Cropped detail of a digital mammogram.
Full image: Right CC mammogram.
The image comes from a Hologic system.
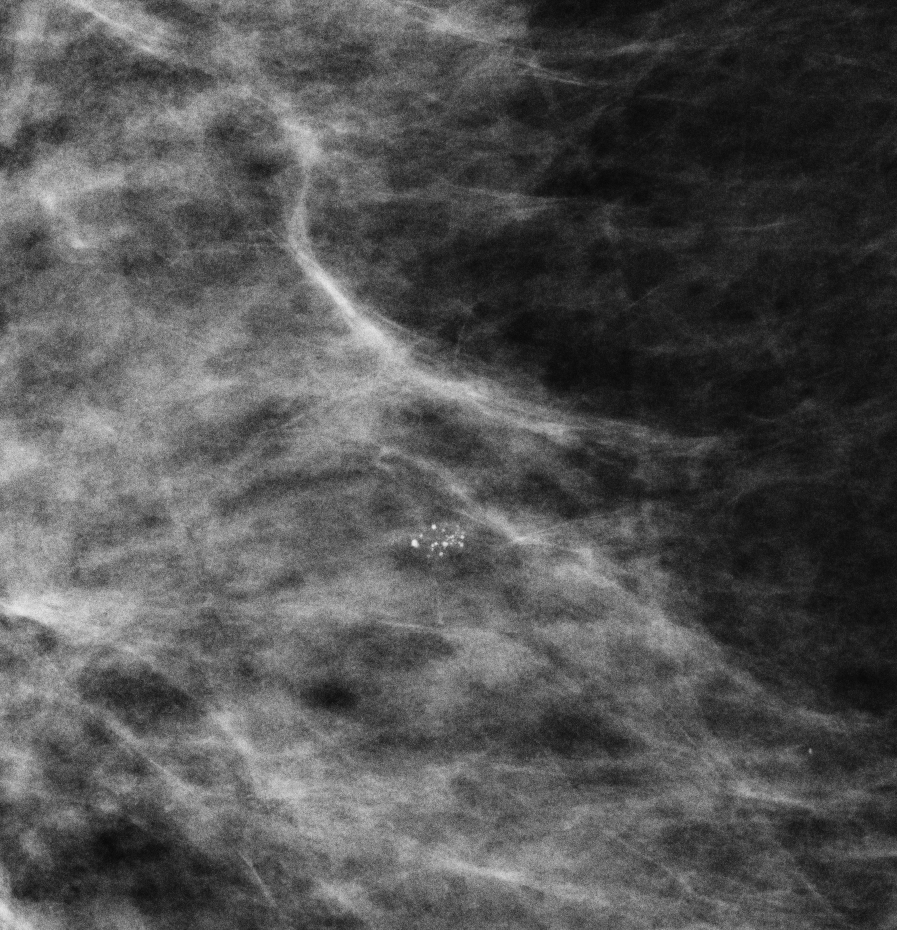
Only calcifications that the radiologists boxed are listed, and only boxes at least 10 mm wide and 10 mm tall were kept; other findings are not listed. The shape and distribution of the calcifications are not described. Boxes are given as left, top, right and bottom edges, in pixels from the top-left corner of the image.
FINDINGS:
In the image, one box marks microcalcifications, at {"left": 261, "top": 446, "right": 576, "bottom": 675}.